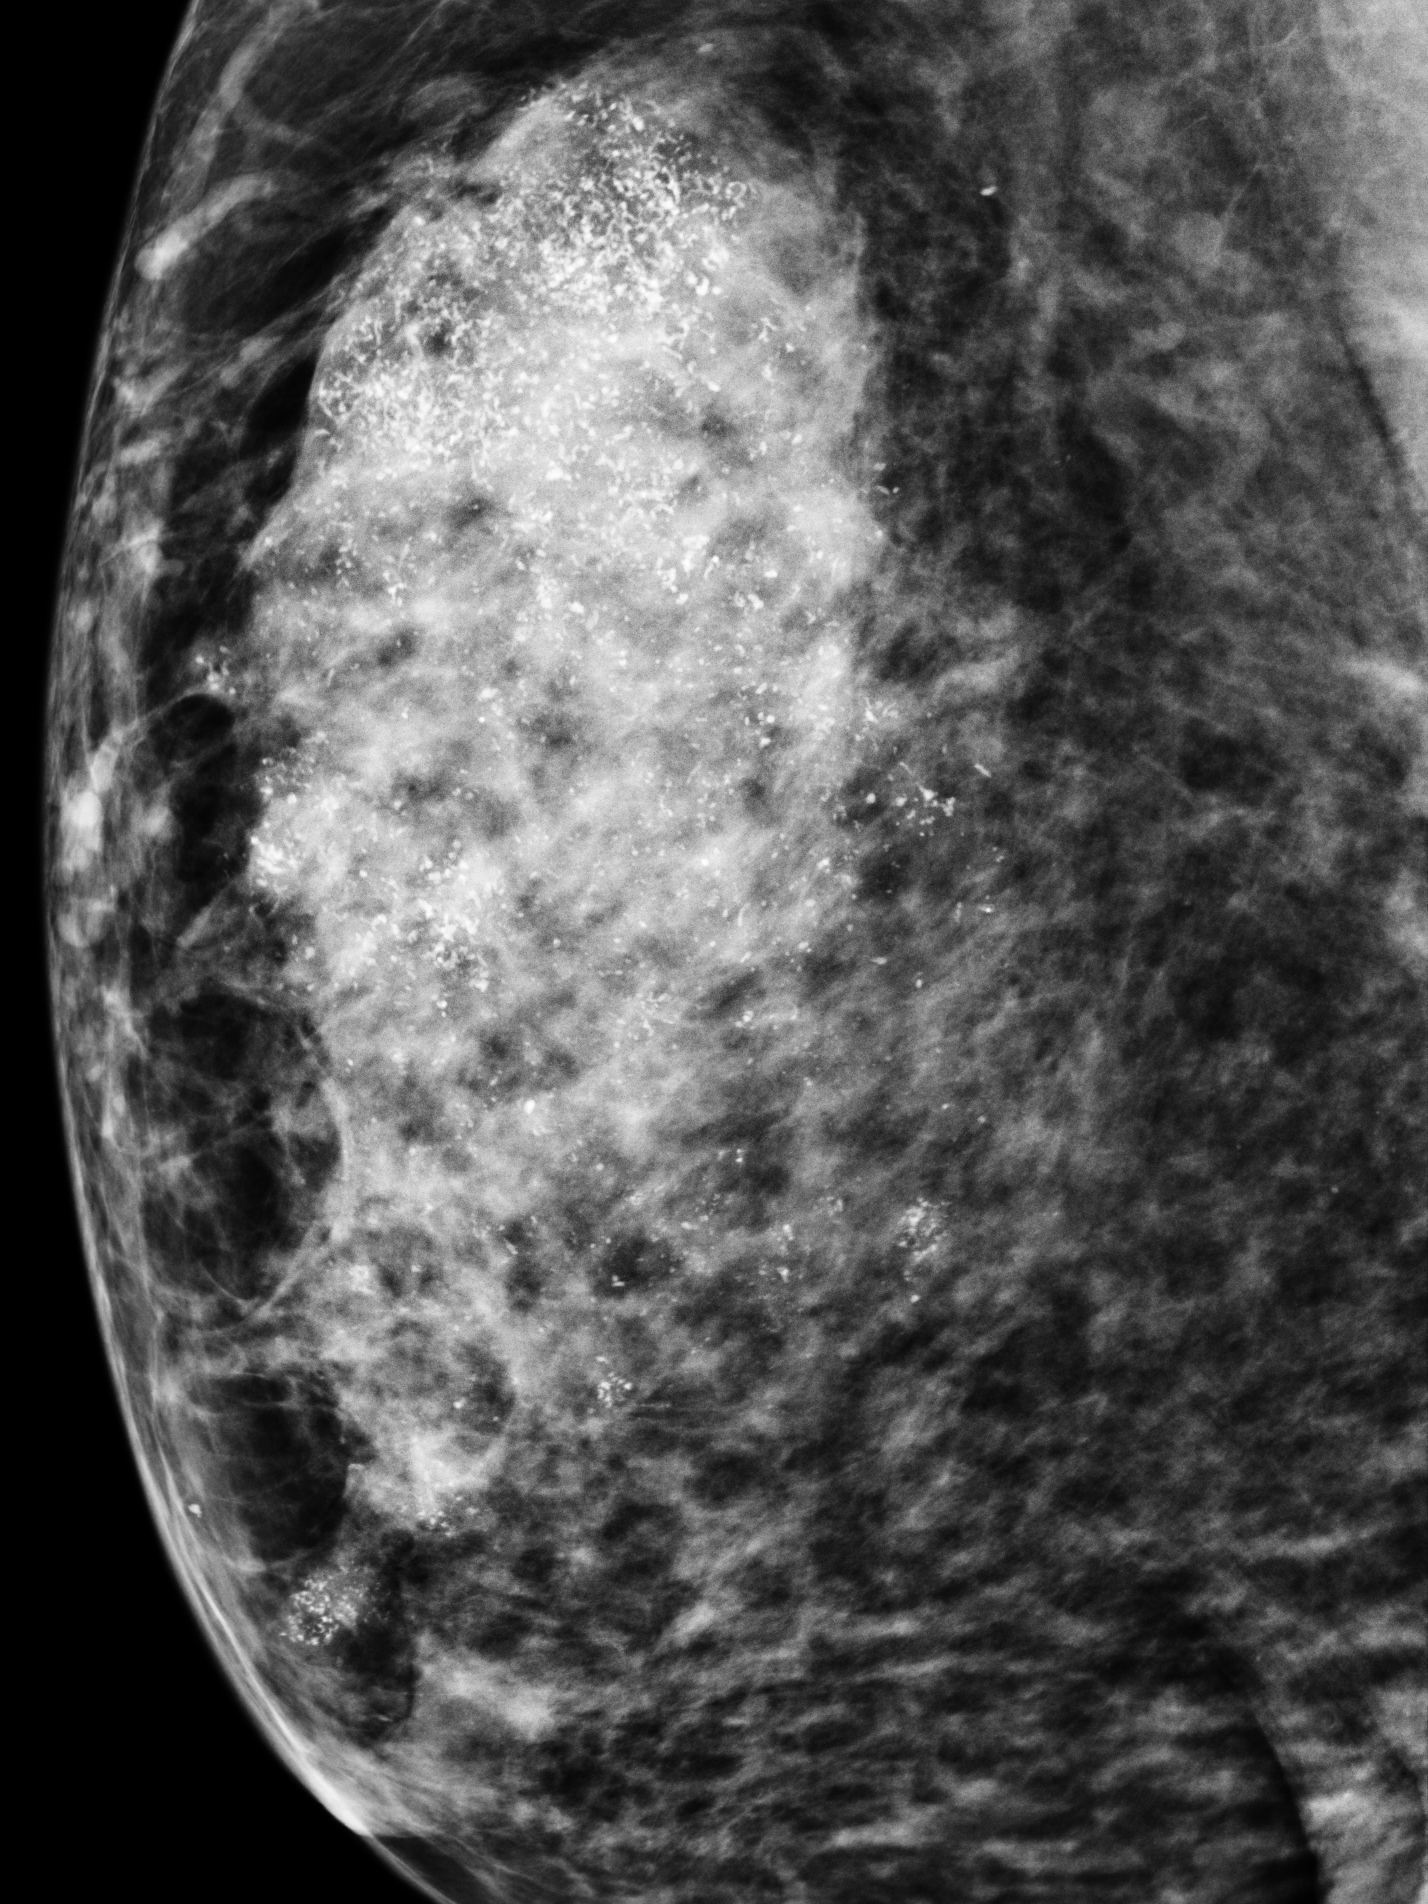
Part of a mammogram, cropped from the full view.
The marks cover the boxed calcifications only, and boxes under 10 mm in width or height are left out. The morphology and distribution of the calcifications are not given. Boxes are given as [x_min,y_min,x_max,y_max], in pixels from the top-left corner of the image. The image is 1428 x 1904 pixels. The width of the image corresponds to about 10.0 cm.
{"finding": "calcifications", "boxes": [[190,36,1028,1649]], "box_sizes": ["59 x 113 mm"]}